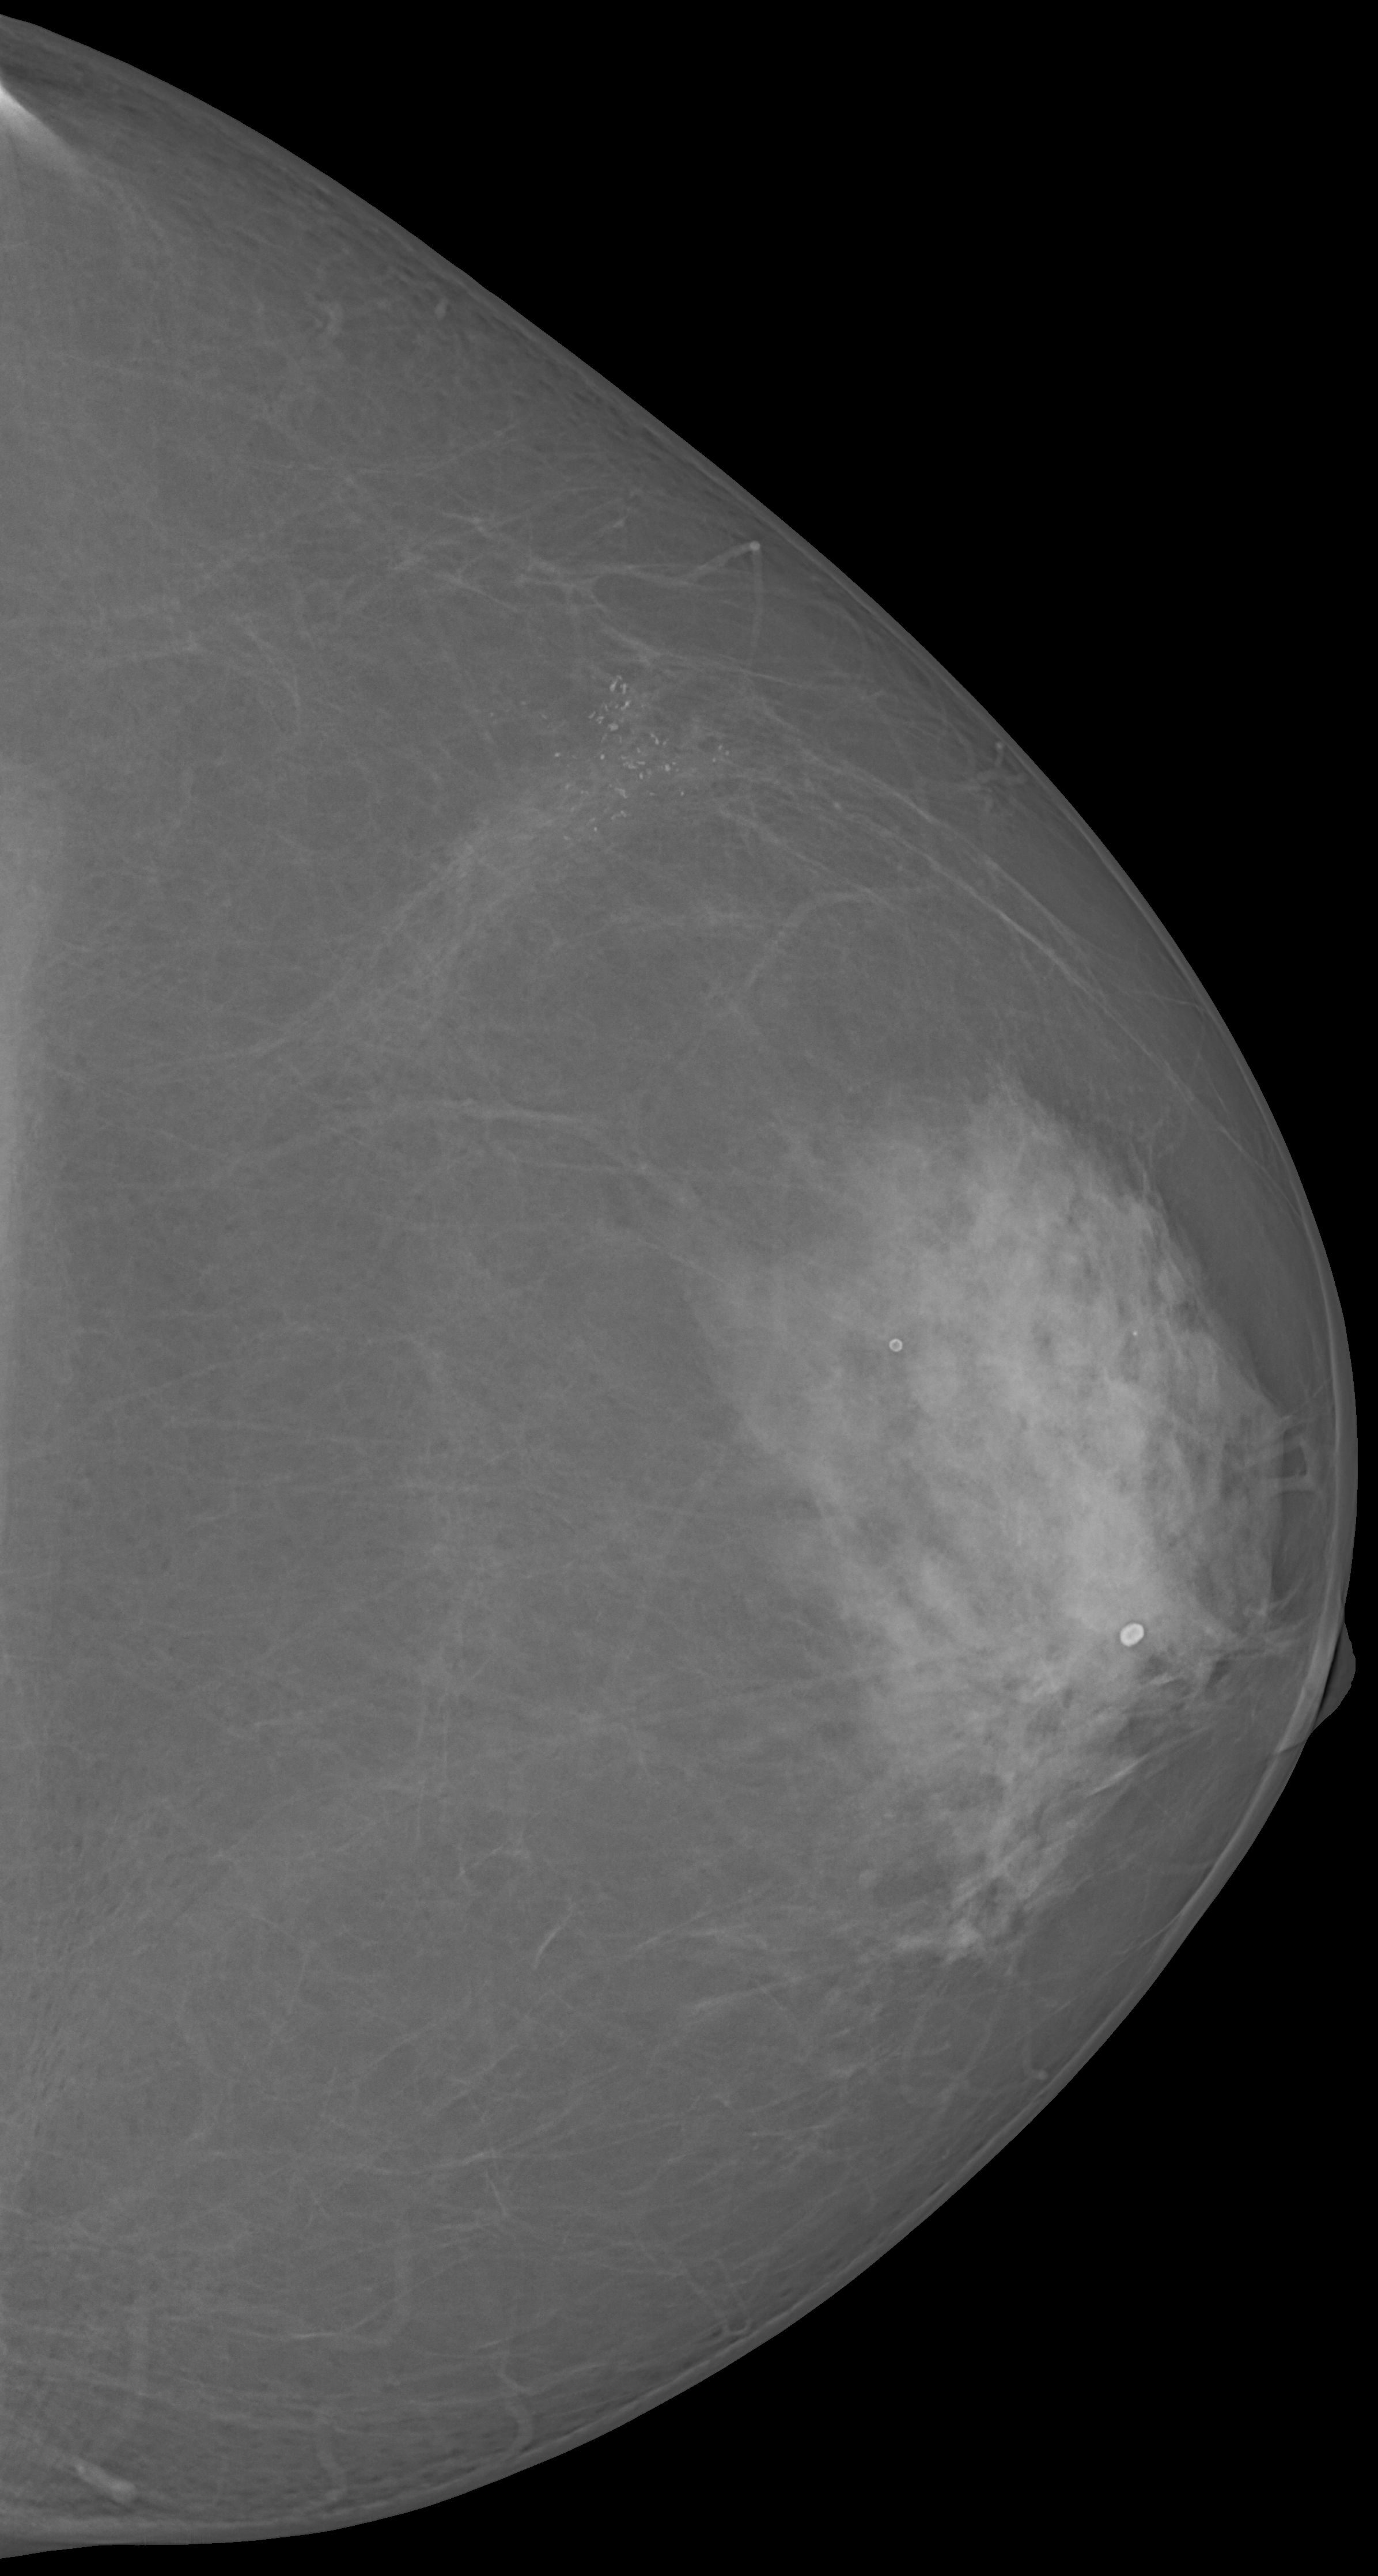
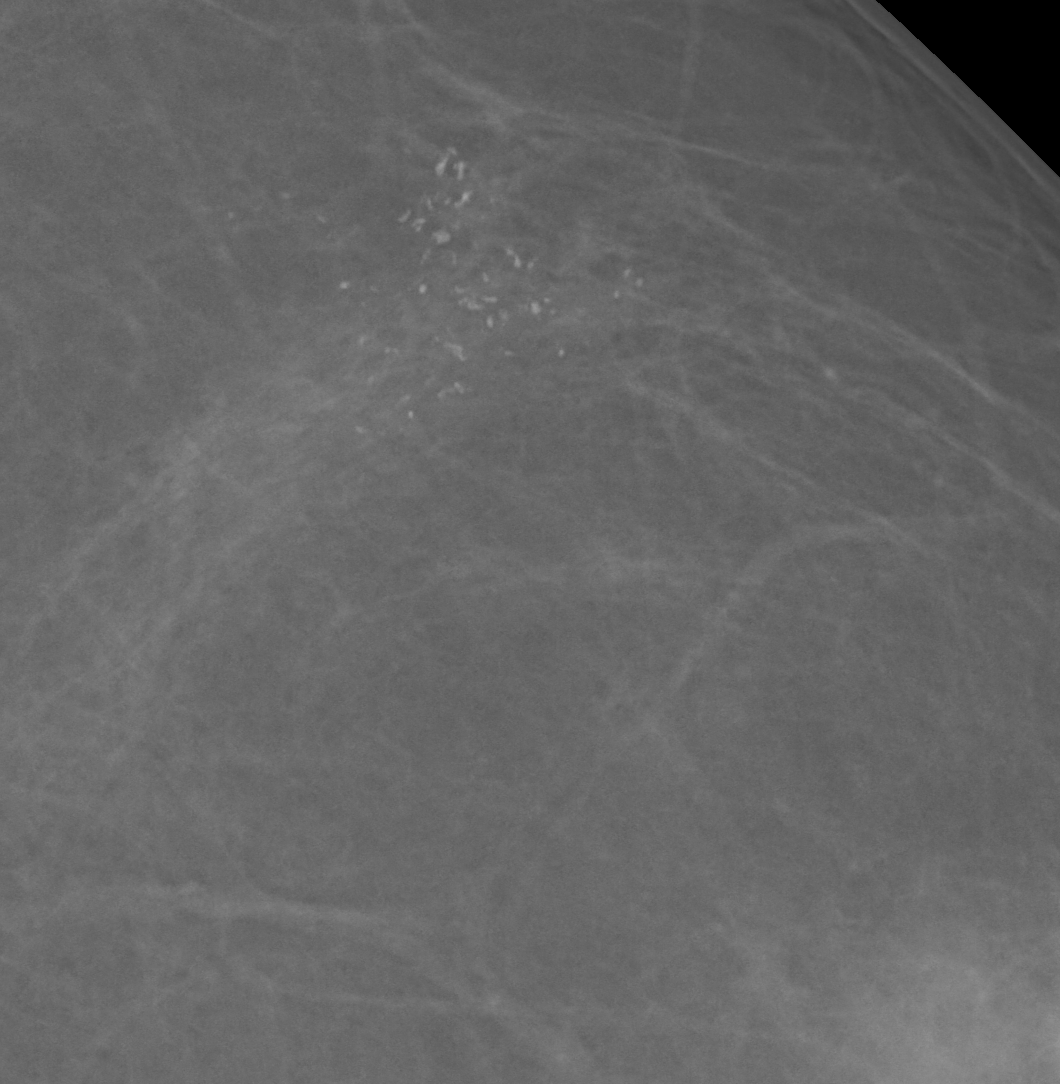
Mammogram of the left breast, CC view.
Acquired on a Philips unit.
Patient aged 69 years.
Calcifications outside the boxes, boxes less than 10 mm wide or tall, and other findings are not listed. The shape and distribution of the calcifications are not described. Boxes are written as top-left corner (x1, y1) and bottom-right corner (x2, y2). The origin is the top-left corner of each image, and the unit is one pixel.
The radiologists marked calcifications in image 1: (x1=476, y1=662, x2=736, y2=863).
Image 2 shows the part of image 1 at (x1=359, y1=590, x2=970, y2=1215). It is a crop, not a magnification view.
Calcifications are marked in image 2 (one box): (x1=203, y1=124, x2=654, y2=474).